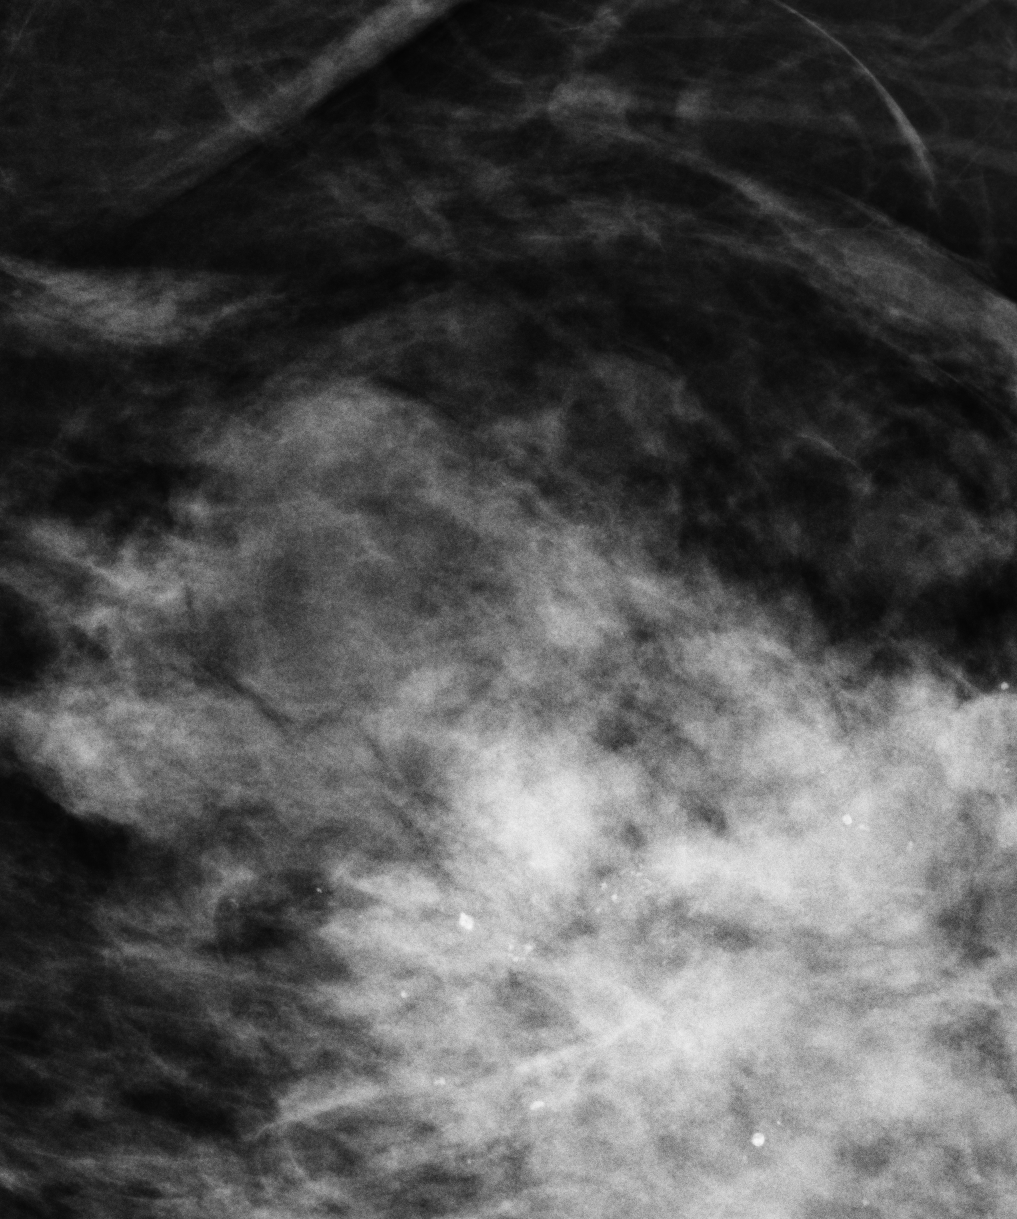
Part of a mammogram, cropped from the full view.
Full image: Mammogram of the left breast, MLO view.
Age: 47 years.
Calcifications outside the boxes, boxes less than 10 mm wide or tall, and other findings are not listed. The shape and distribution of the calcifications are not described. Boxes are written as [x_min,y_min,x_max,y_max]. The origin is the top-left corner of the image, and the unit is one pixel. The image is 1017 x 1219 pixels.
In the image, two boxes mark calcifications, at [381,798,737,1077] and [412,837,699,1026].